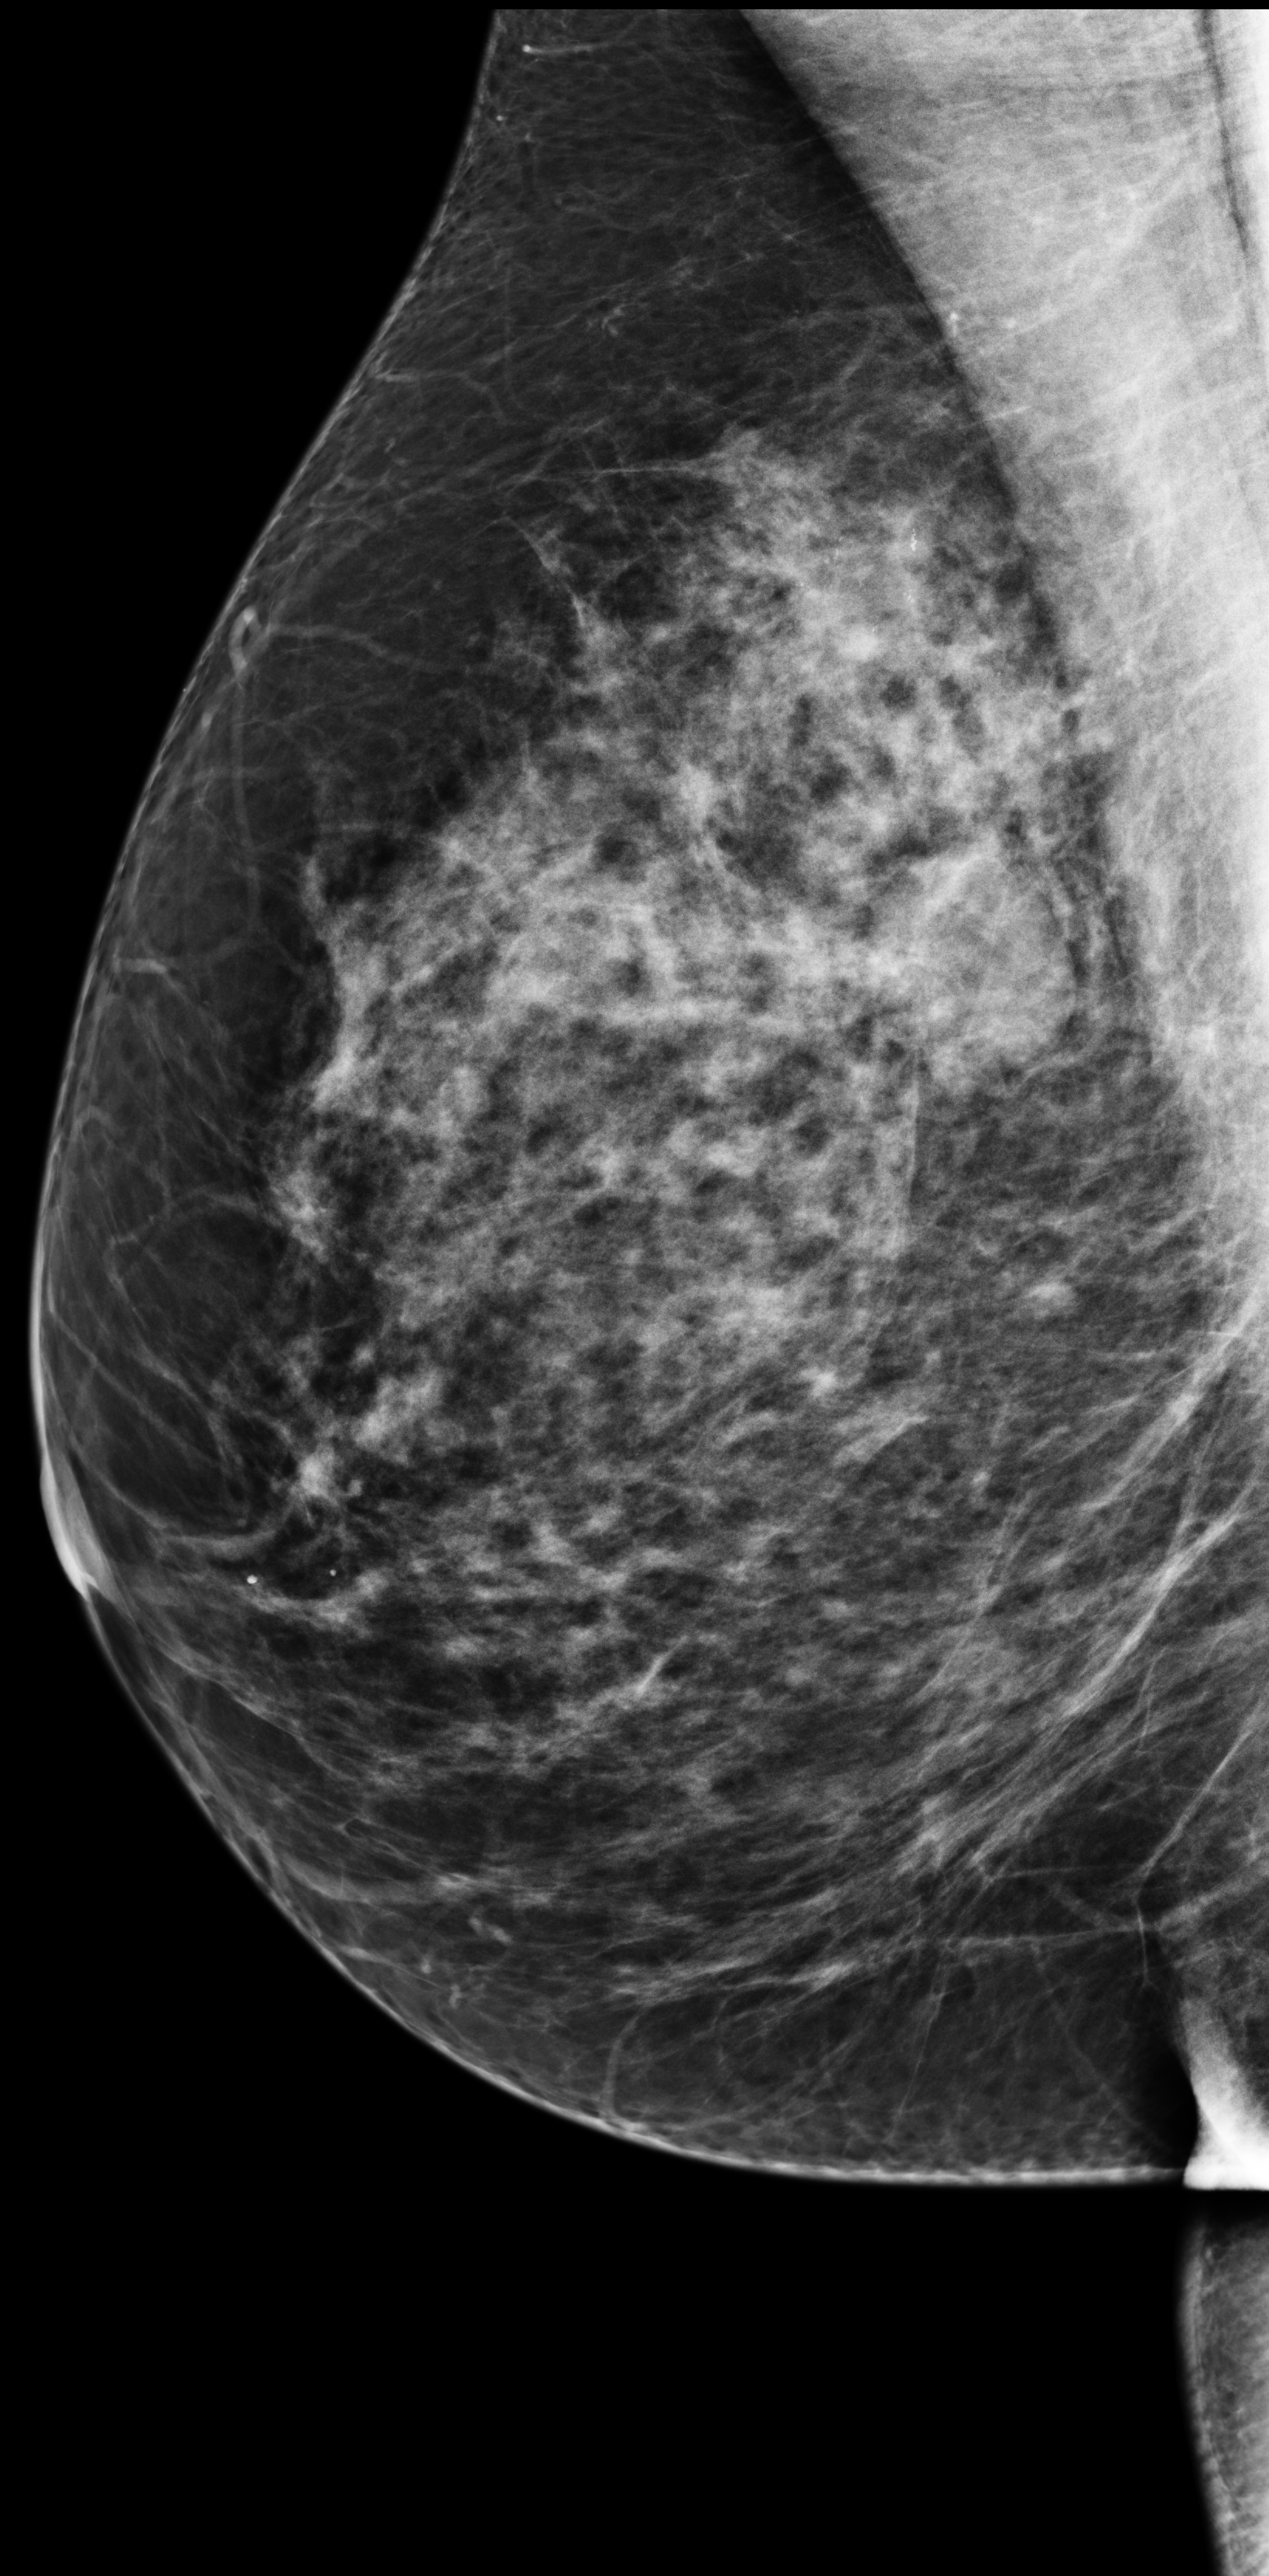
Digital mammography, right breast, mediolateral oblique (MLO) projection.
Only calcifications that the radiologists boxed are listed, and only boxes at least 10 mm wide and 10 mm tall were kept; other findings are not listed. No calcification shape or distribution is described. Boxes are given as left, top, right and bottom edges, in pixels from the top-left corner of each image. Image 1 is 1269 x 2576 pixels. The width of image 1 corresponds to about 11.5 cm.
Calcifications are marked in image 1 (one box): {"left": 790, "top": 456, "right": 974, "bottom": 640}.
Size of the box: about 17 x 17 mm (width x height).
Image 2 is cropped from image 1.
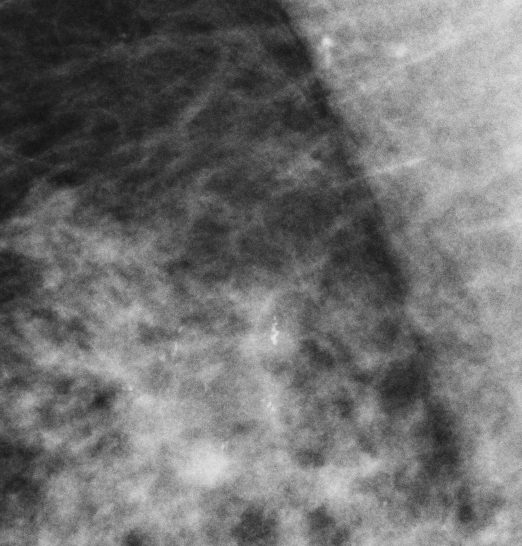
In image 2, the box around the marked calcifications lies at {"left": 115, "top": 222, "right": 353, "bottom": 460}.